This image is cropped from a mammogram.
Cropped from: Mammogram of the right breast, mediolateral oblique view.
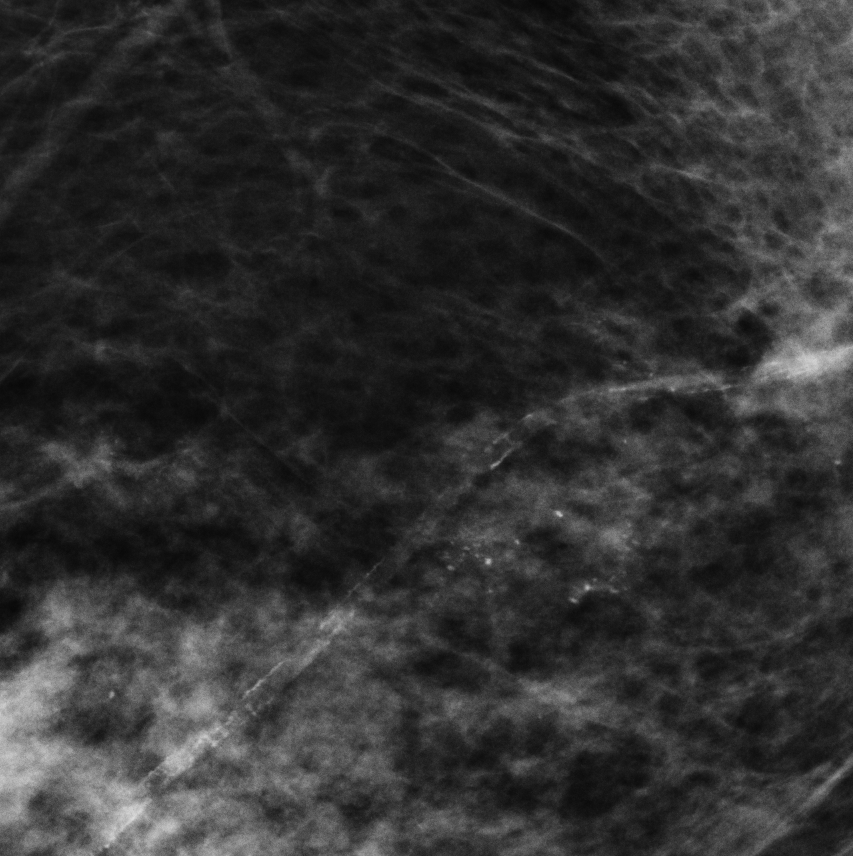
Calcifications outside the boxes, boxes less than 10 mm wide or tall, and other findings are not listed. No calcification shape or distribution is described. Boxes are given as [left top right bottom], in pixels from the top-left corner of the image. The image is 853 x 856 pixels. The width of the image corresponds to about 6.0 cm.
Marked: calcifications, at [416 390 727 609].
The box measures about 22 x 15 mm (width x height).